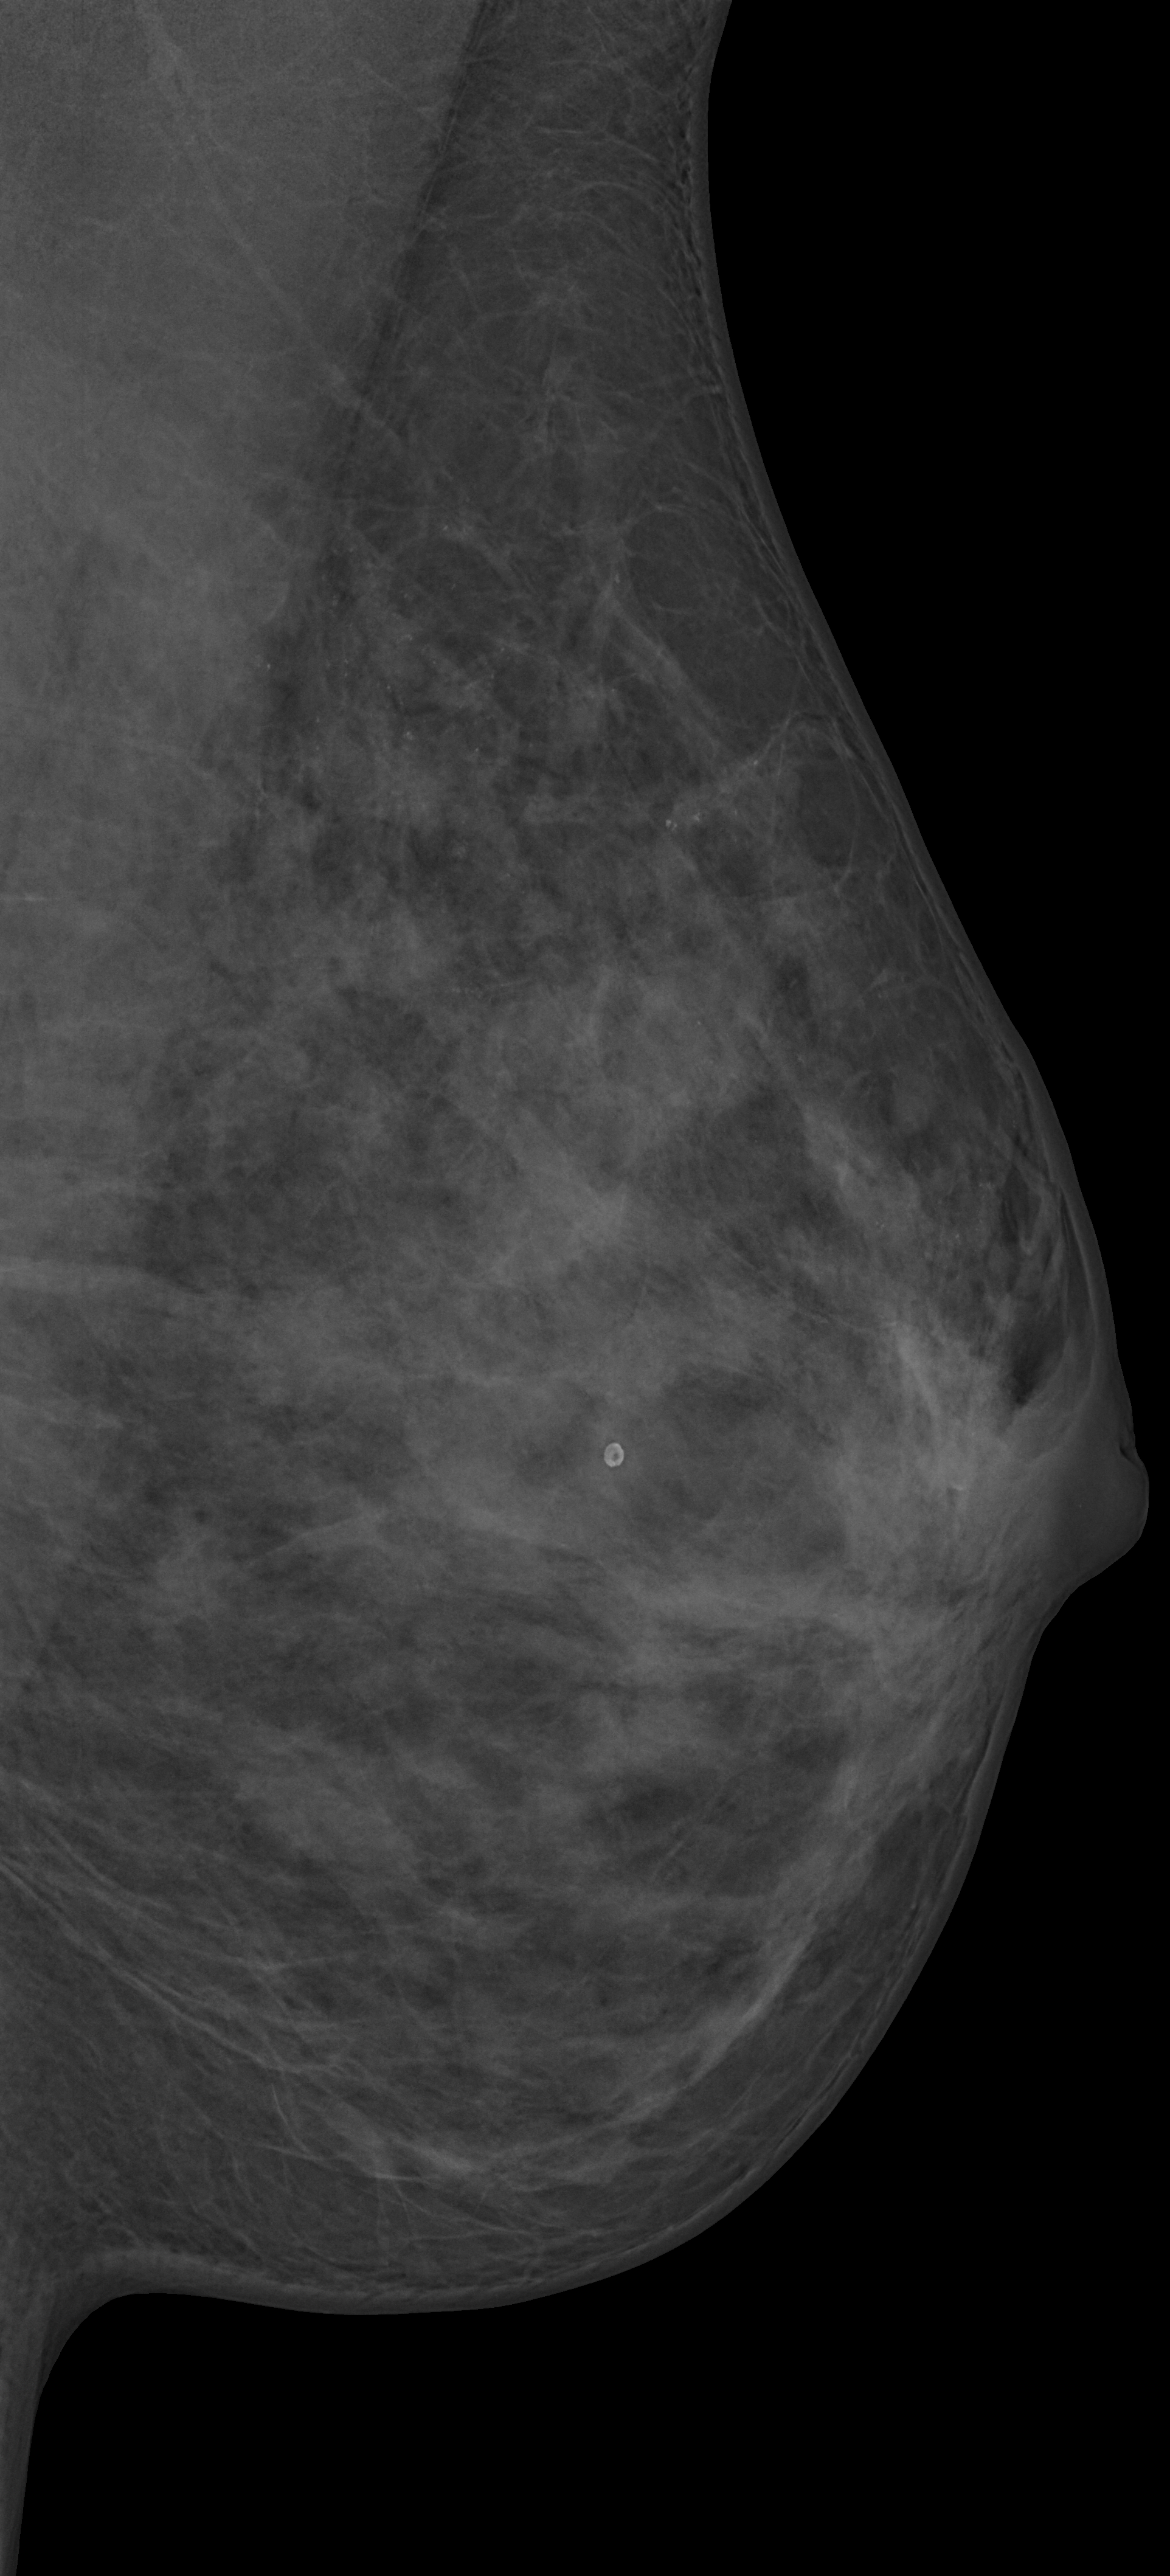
Digital mammography, left breast, mediolateral oblique (MLO) projection.
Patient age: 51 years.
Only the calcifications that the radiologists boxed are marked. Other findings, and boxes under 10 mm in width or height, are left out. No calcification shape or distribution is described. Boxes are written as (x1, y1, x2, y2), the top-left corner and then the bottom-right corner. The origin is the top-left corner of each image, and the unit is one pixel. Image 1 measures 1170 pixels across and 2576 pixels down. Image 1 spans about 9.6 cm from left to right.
Marked in image 1: calcifications, at (317, 572, 496, 841).
The box measures about 15 x 22 mm (width x height).
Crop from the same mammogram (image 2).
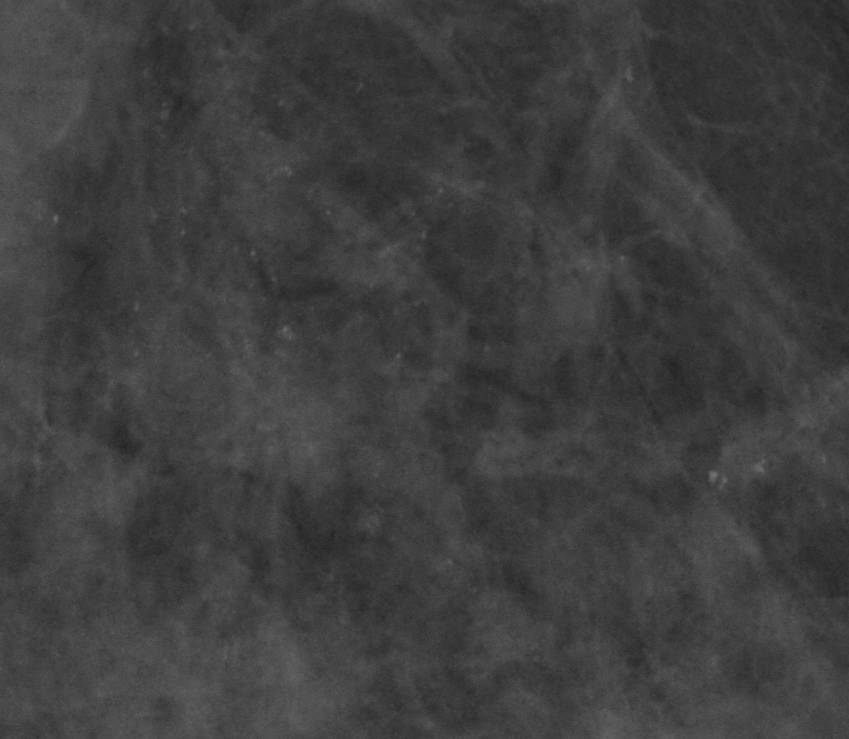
In image 2, the box around the marked calcifications lies at (135, 64, 430, 506).